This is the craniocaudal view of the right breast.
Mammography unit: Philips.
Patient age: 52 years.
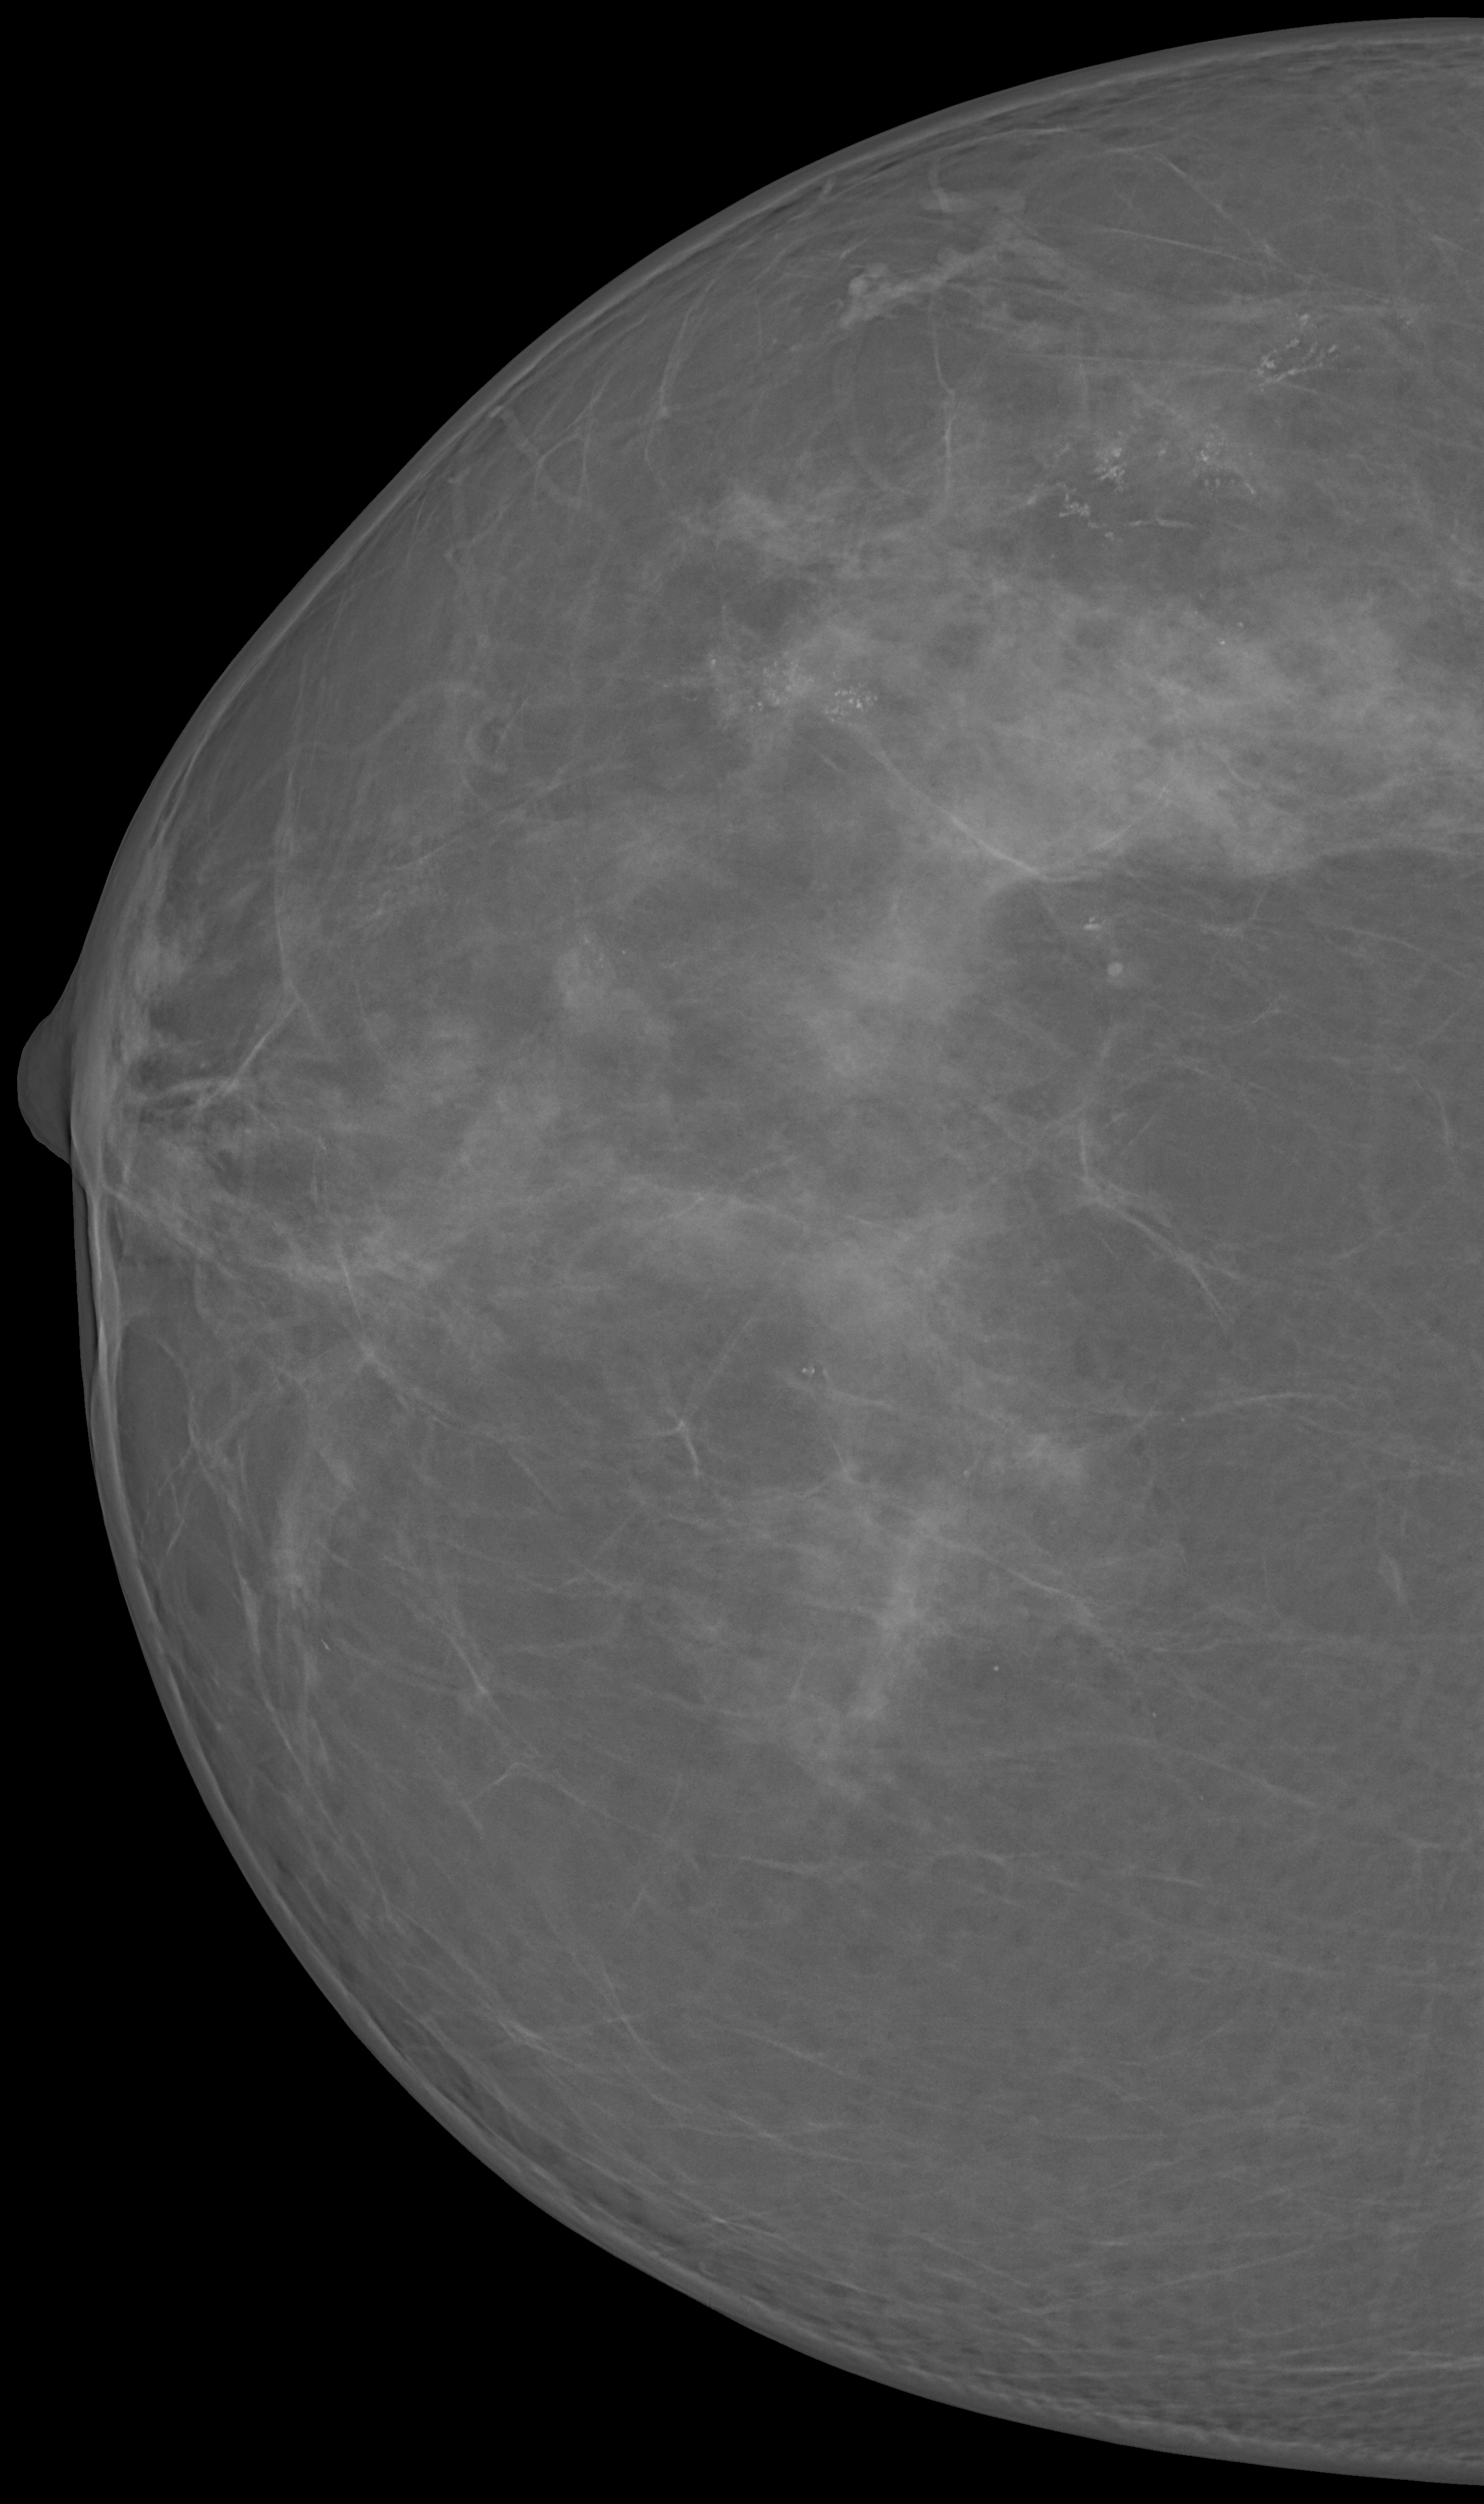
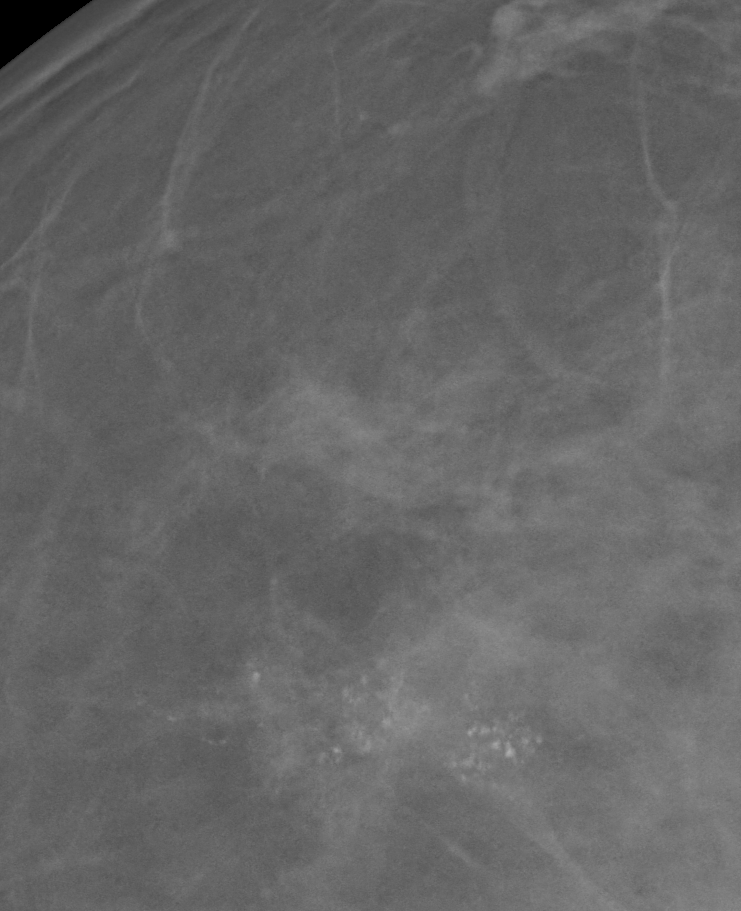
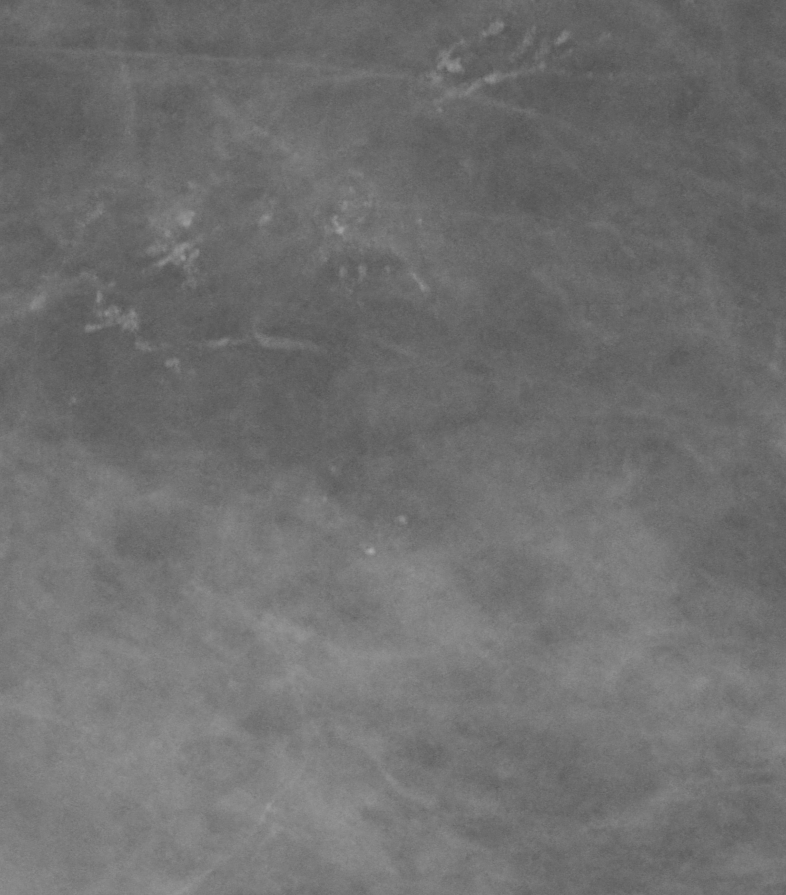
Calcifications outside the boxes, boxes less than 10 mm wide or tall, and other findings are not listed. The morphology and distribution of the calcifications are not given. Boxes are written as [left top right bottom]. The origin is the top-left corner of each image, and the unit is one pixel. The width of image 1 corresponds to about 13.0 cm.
Marked microcalcifications in image 1: [670 644 884 763]; [1037 387 1187 558]
Box sizes (width x height): about 19 x 10 mm; 13 x 15 mm
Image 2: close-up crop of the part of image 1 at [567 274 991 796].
Marked microcalcifications in image 2: [179 645 554 854]
Image 2 contains the first of the boxes listed for image 1.
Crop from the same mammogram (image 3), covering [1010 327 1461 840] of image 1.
Marked microcalcifications in image 3: [47 105 309 403]
Image 3 contains the second of the boxes listed for image 1.